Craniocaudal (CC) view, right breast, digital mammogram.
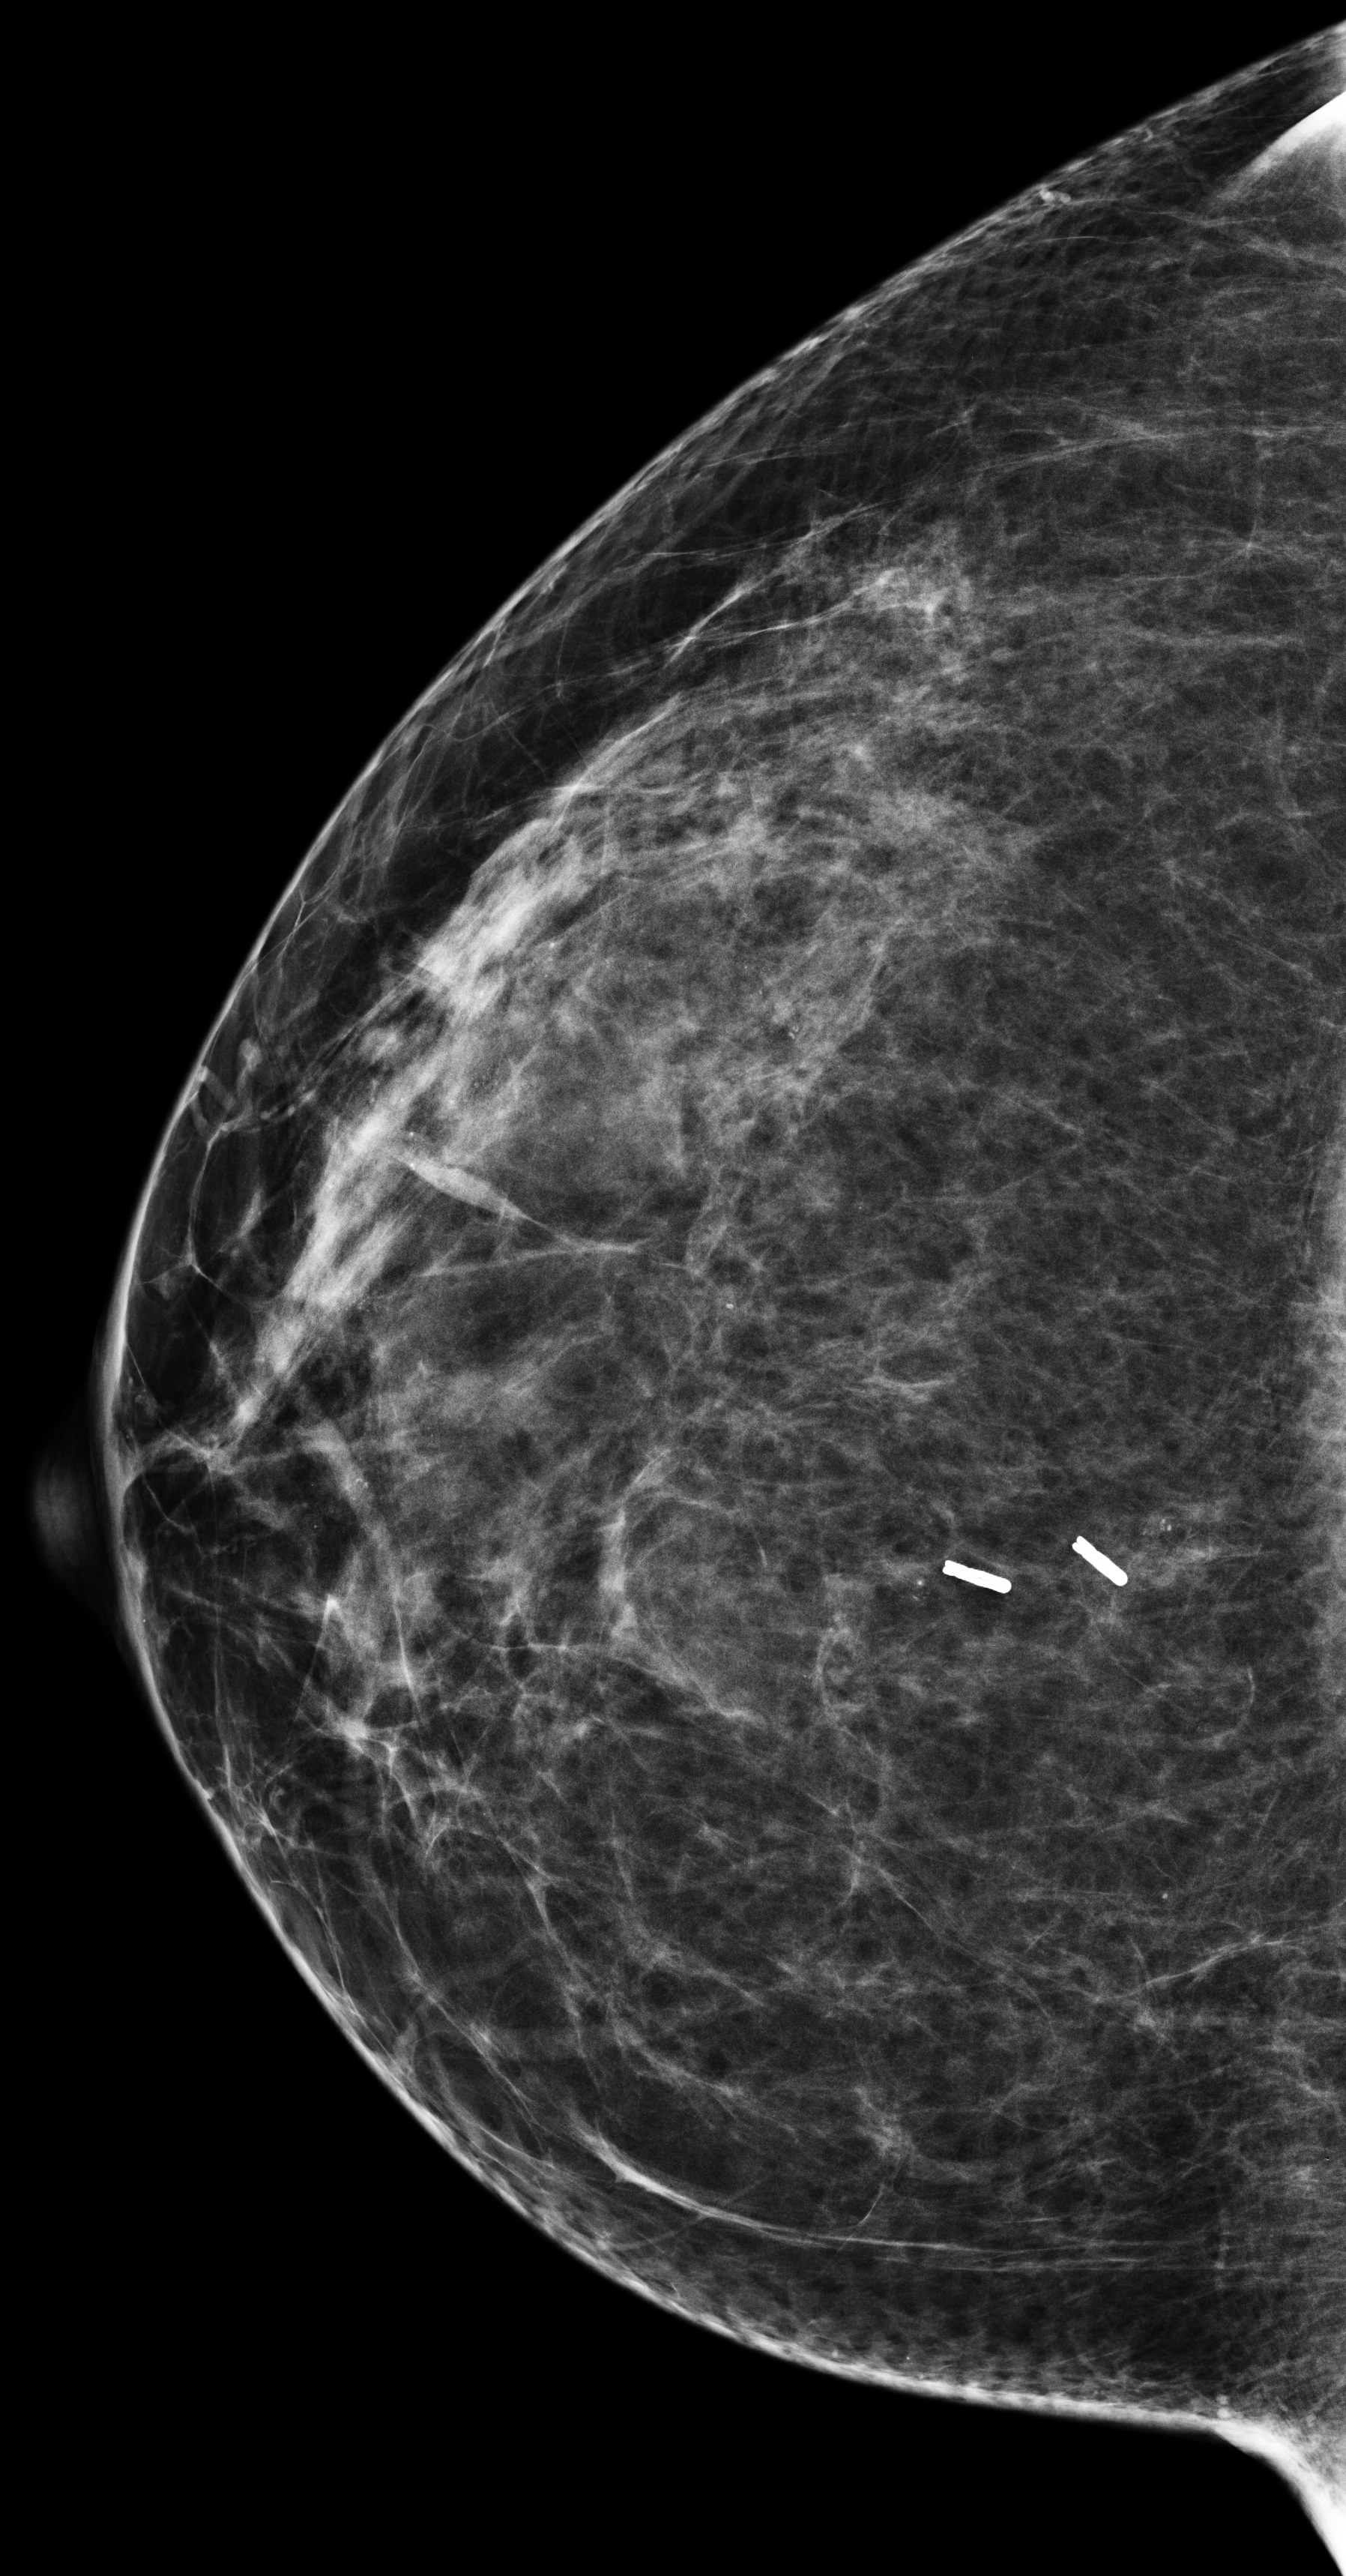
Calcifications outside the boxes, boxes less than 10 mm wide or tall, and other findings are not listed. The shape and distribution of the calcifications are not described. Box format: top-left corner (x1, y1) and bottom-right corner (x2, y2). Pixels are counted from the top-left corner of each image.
Marked microcalcifications in image 1: (x1=298, y1=933, x2=726, y2=1164)
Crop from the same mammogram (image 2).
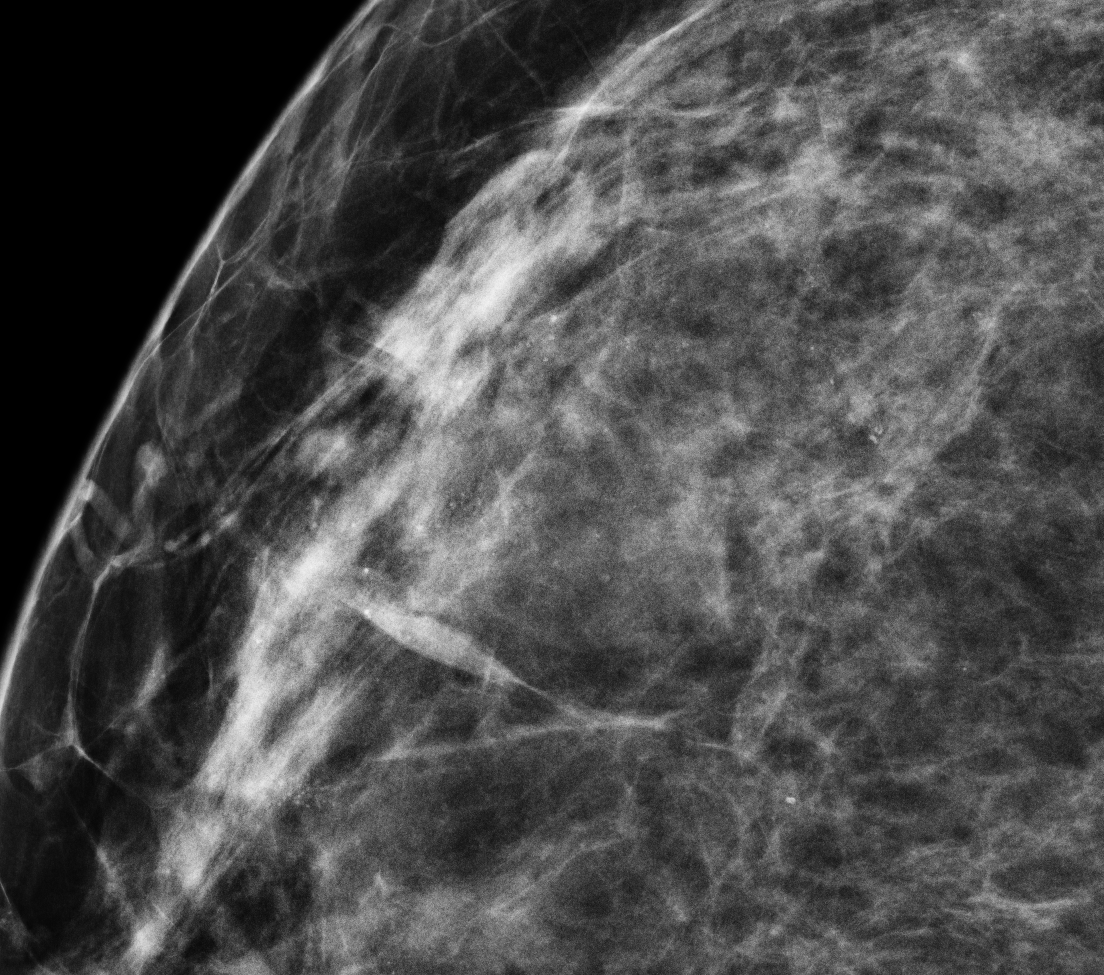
Marked microcalcifications in image 2: (x1=214, y1=302, x2=786, y2=610)